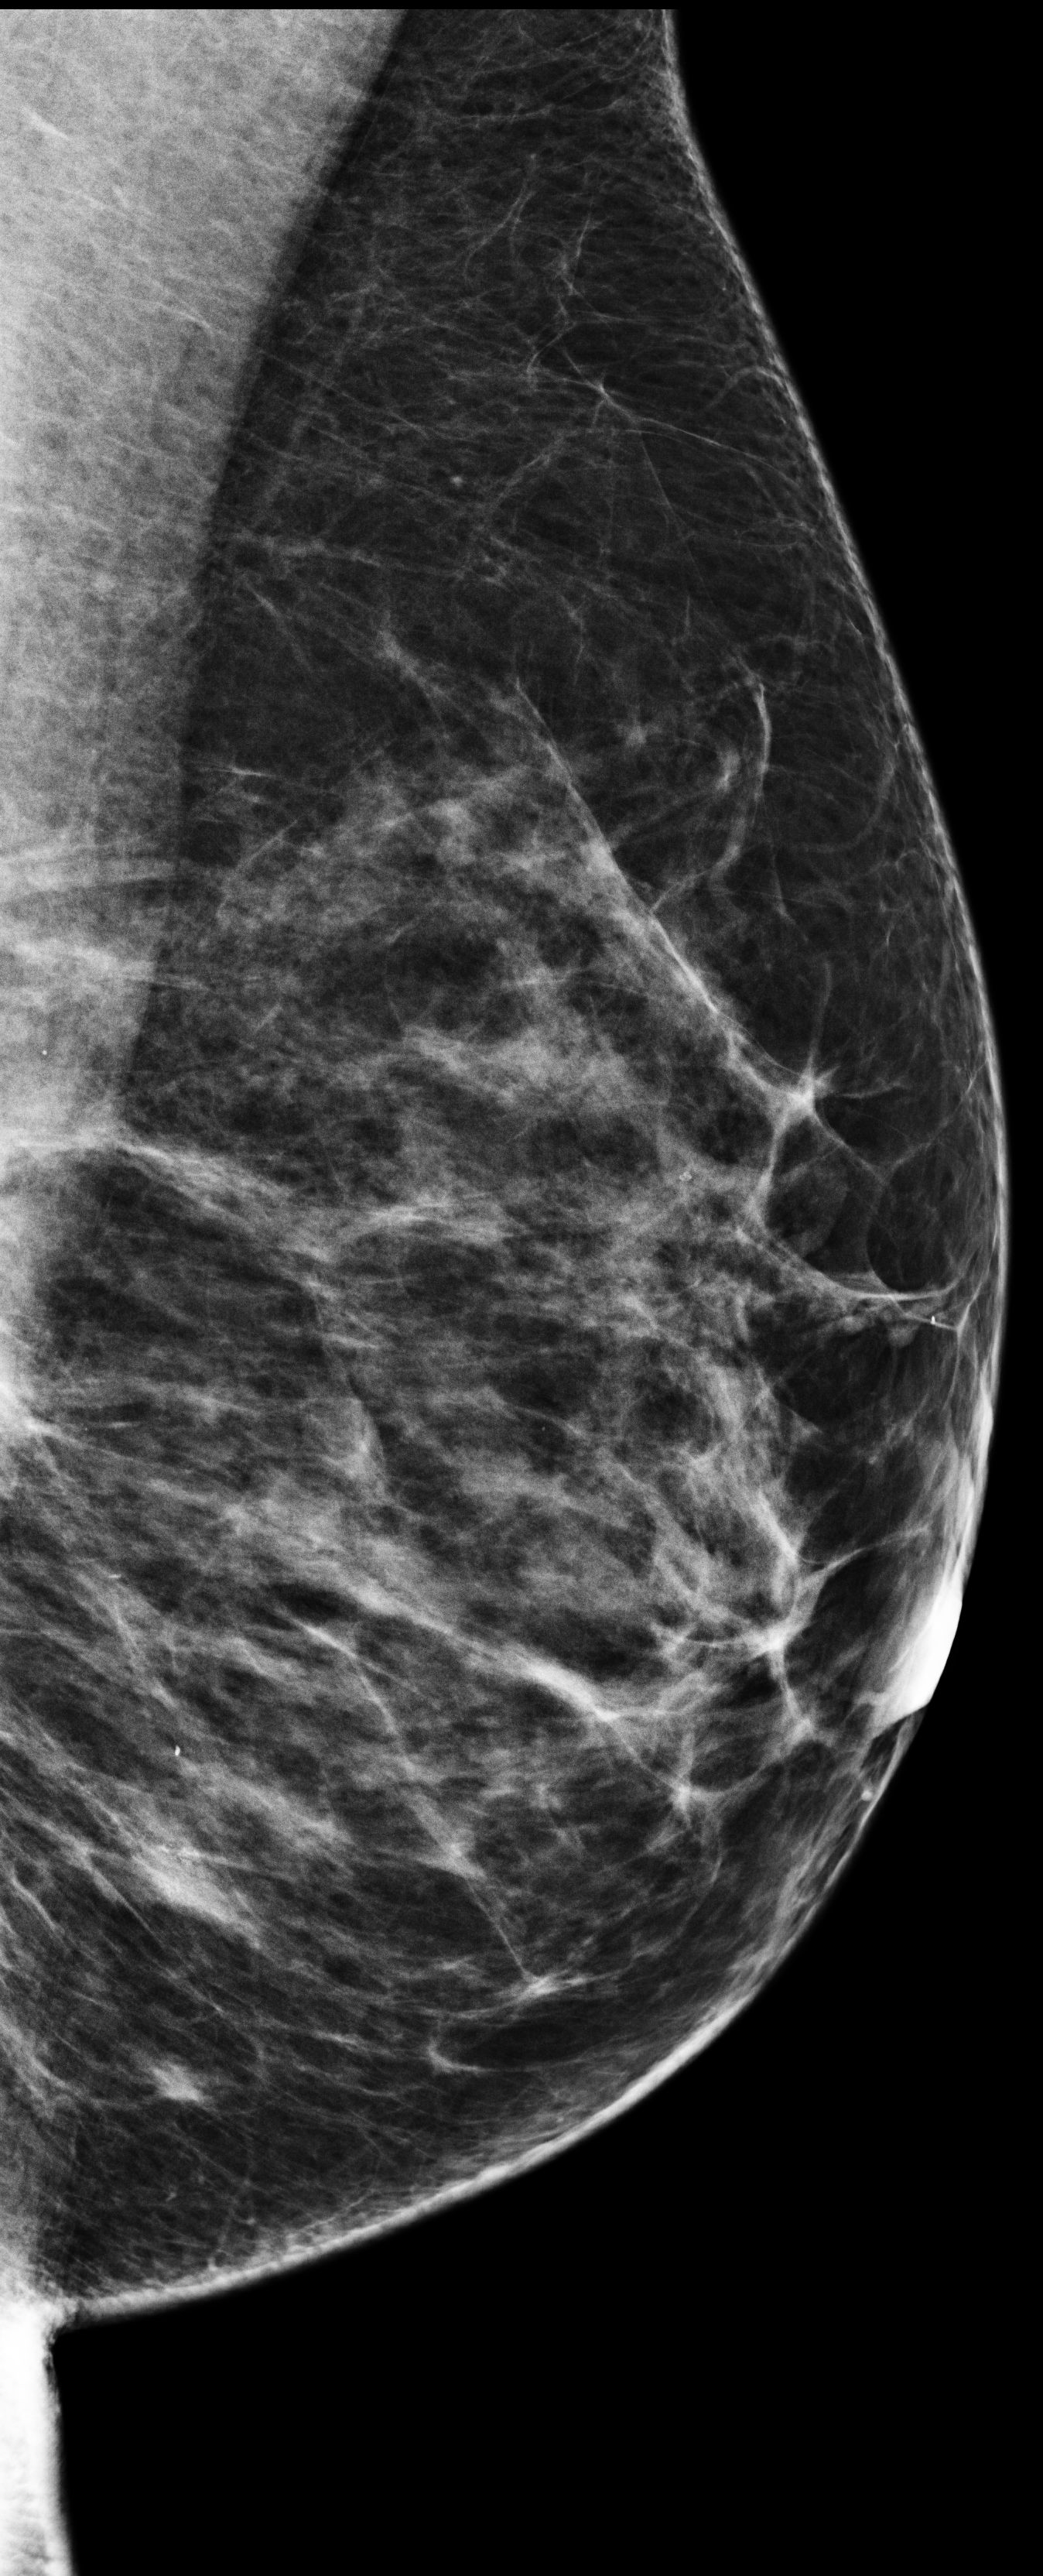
Left mediolateral oblique mammogram.
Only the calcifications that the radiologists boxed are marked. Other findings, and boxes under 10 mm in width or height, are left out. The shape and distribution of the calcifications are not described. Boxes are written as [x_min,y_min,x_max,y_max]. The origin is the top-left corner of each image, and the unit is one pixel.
{"image": 1, "finding": "calcifications", "boxes": [[107,1793,238,1919]]}
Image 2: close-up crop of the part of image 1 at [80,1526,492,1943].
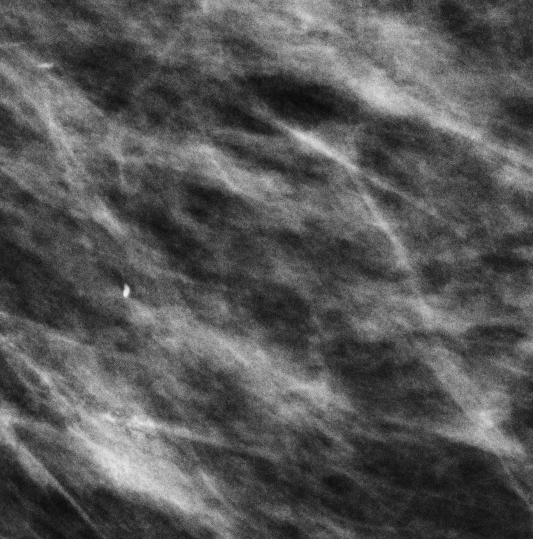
{"image": 2, "finding": "calcifications", "boxes": [[35,345,204,508]]}